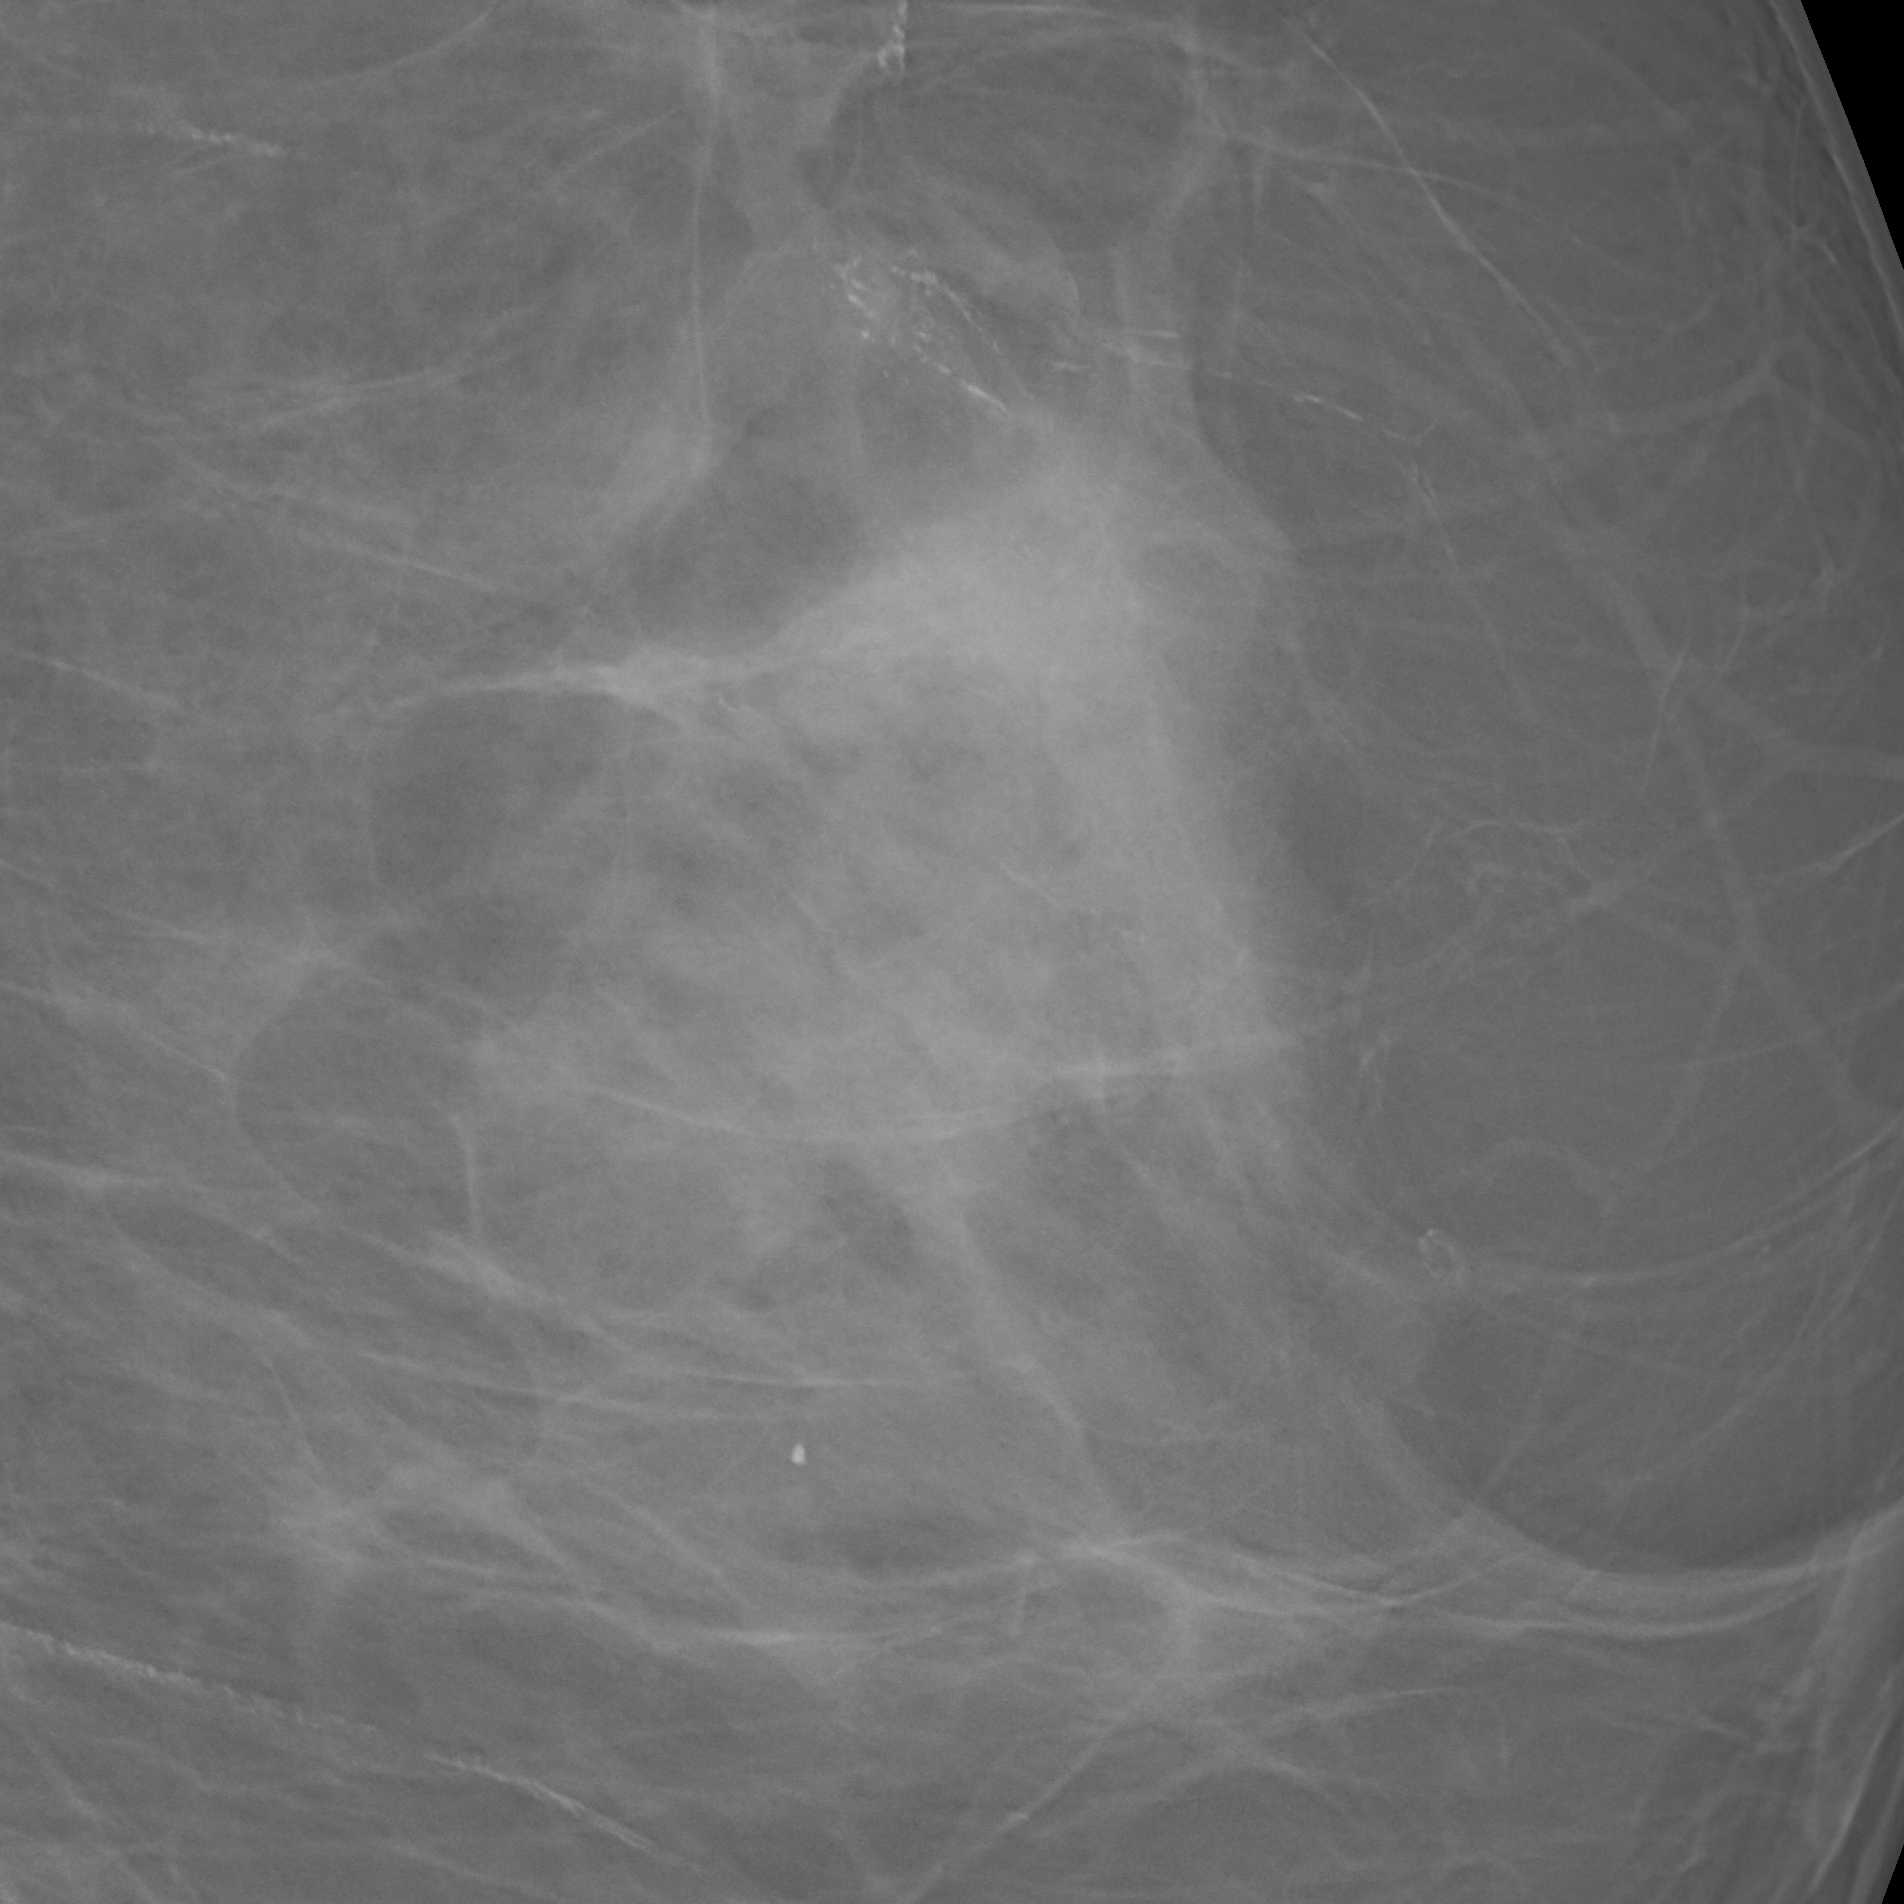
This image is cropped from a mammogram.
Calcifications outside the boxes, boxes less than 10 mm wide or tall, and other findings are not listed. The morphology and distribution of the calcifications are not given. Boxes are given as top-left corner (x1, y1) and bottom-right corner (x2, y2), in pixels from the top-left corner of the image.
Marked calcifications: {"x1": 739, "y1": 213, "x2": 1459, "y2": 571}